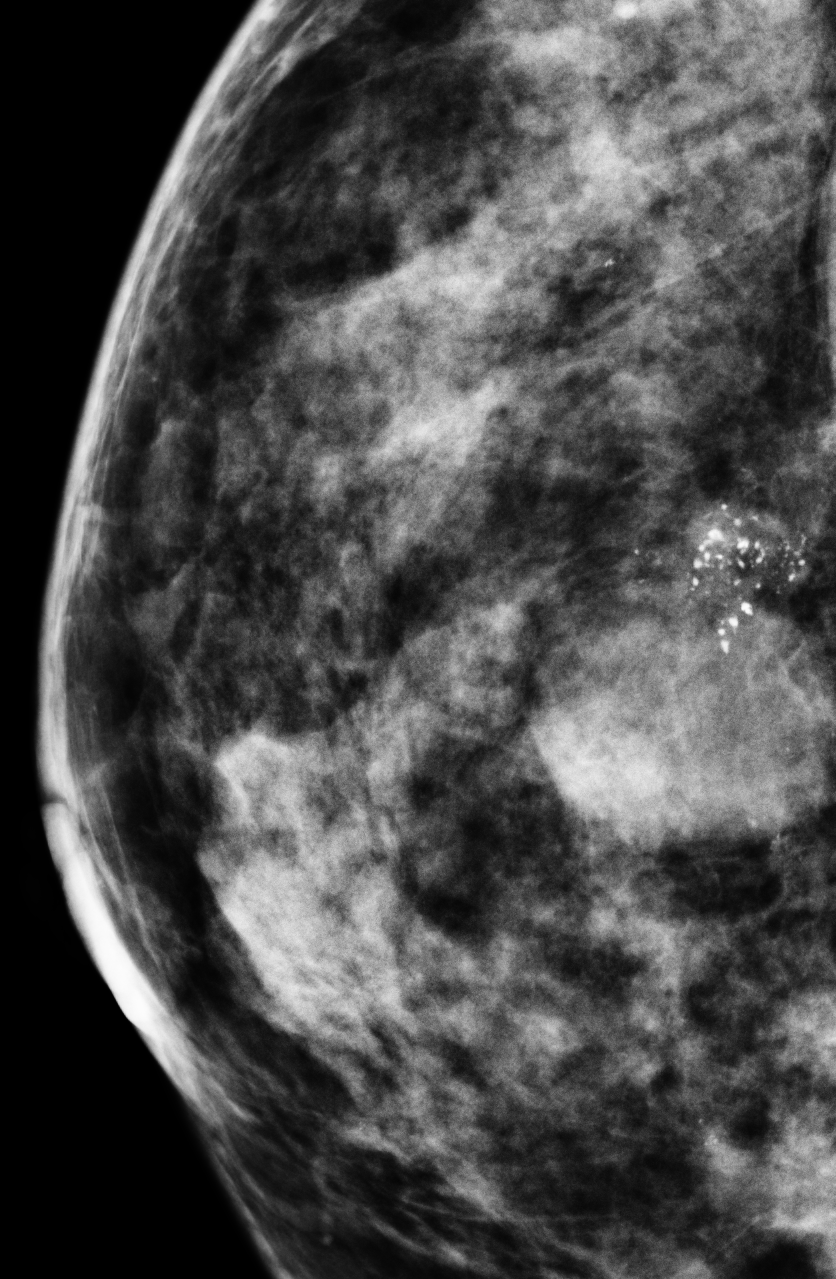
Cropped detail of a digital mammogram.
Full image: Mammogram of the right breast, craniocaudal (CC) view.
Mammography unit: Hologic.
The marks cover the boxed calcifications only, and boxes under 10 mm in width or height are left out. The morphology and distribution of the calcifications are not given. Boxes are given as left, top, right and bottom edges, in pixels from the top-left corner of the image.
{"finding": "microcalcifications", "boxes": [{"left": 540, "top": 489, "right": 826, "bottom": 857}]}